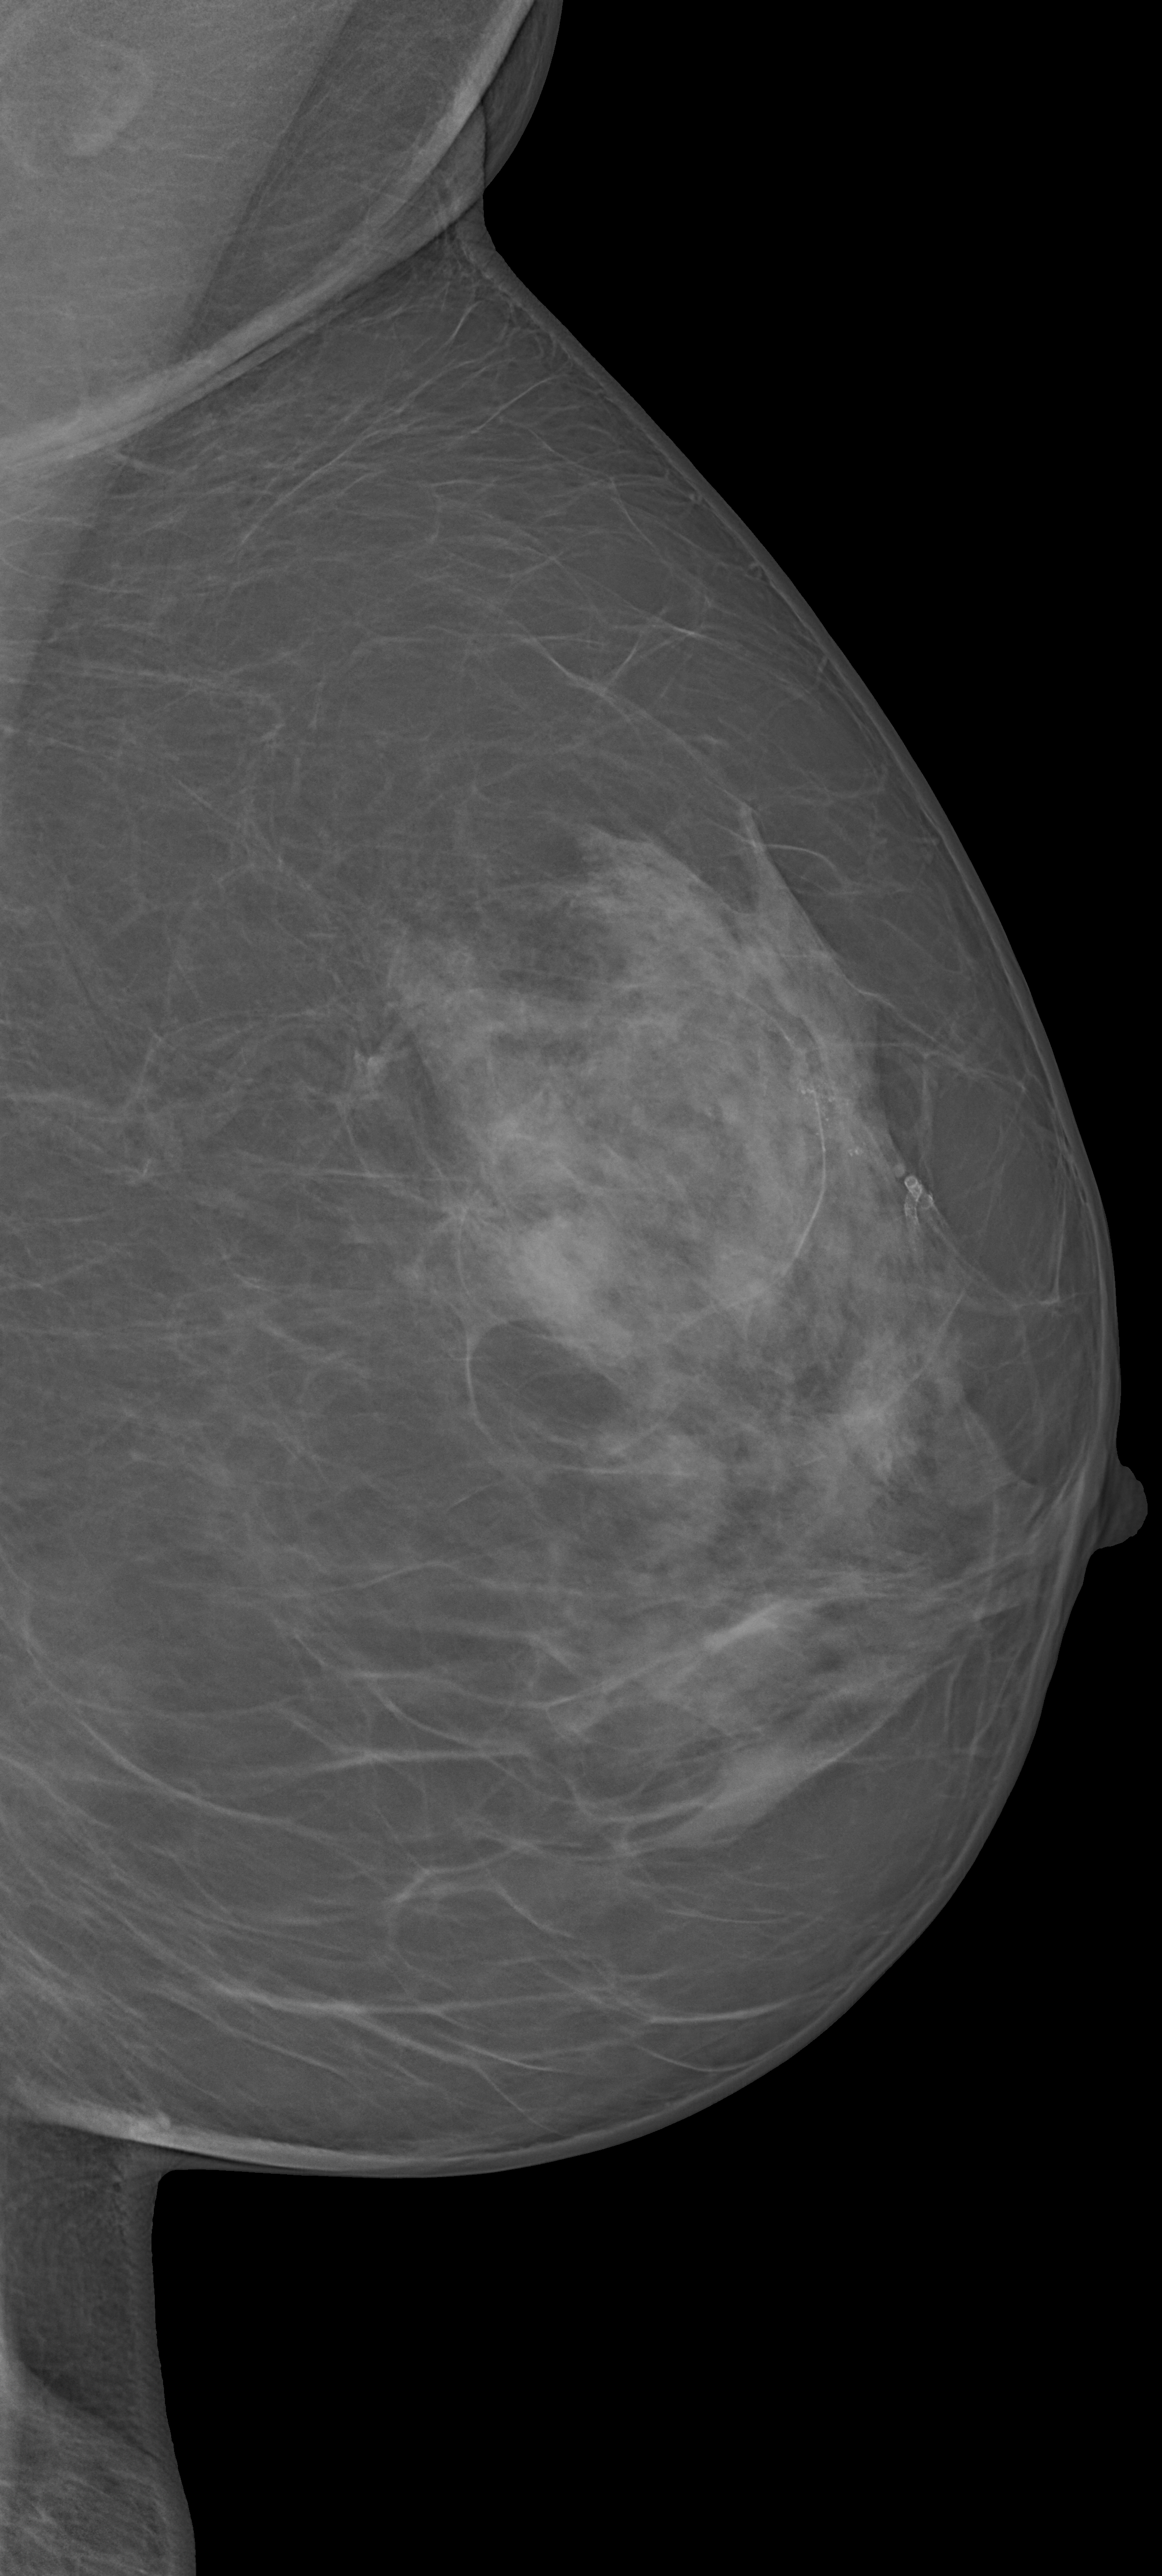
Mediolateral oblique view, left breast, digital mammogram.
Acquired on a Philips unit.
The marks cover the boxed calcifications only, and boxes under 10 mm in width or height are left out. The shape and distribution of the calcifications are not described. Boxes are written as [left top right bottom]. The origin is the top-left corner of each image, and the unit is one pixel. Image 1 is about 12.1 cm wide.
In image 1, one box marks microcalcifications, at [780 1068 882 1175].
The box measures about 11 x 11 mm (width x height).
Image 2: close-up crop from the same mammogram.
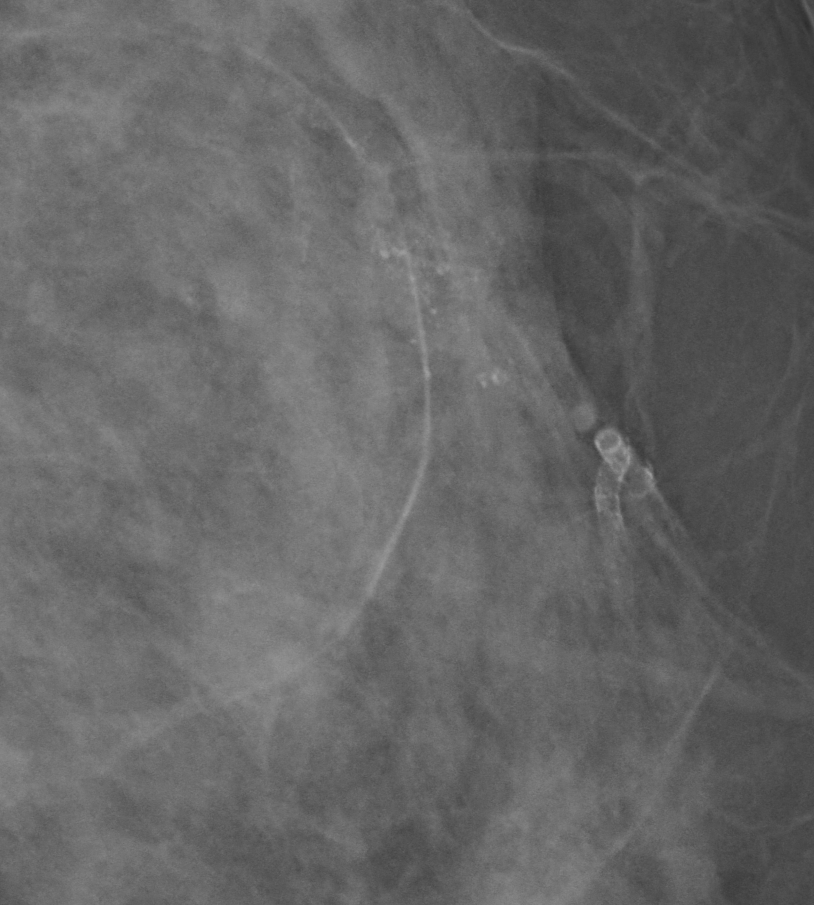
In image 2, the box around the marked calcifications lies at [336 204 548 427].